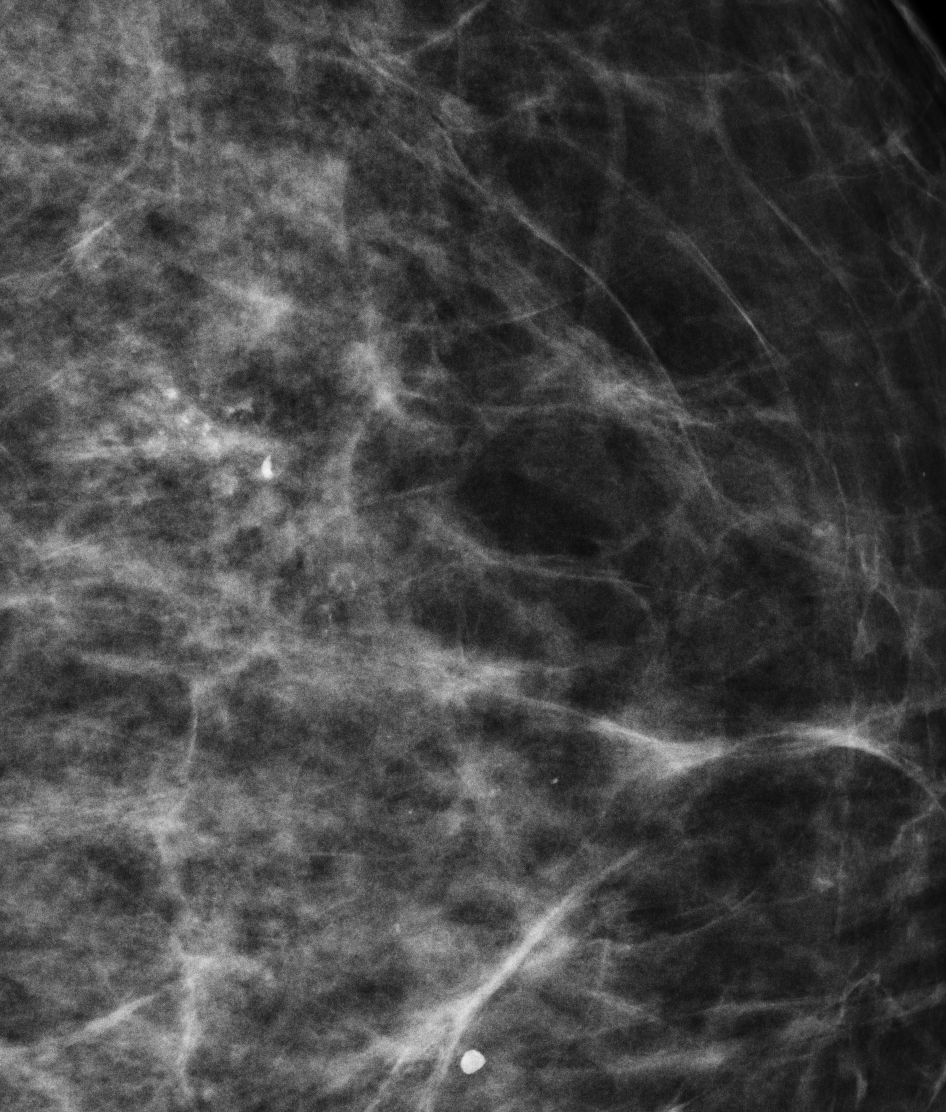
Close-up crop from a mammogram.
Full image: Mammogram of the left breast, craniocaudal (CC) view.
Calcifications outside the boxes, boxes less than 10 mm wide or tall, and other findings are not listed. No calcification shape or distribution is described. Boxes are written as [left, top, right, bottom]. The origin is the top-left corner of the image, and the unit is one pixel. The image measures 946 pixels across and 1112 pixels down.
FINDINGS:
In the image, two boxes mark calcifications, at [68, 296, 318, 530] and [331, 642, 546, 865].